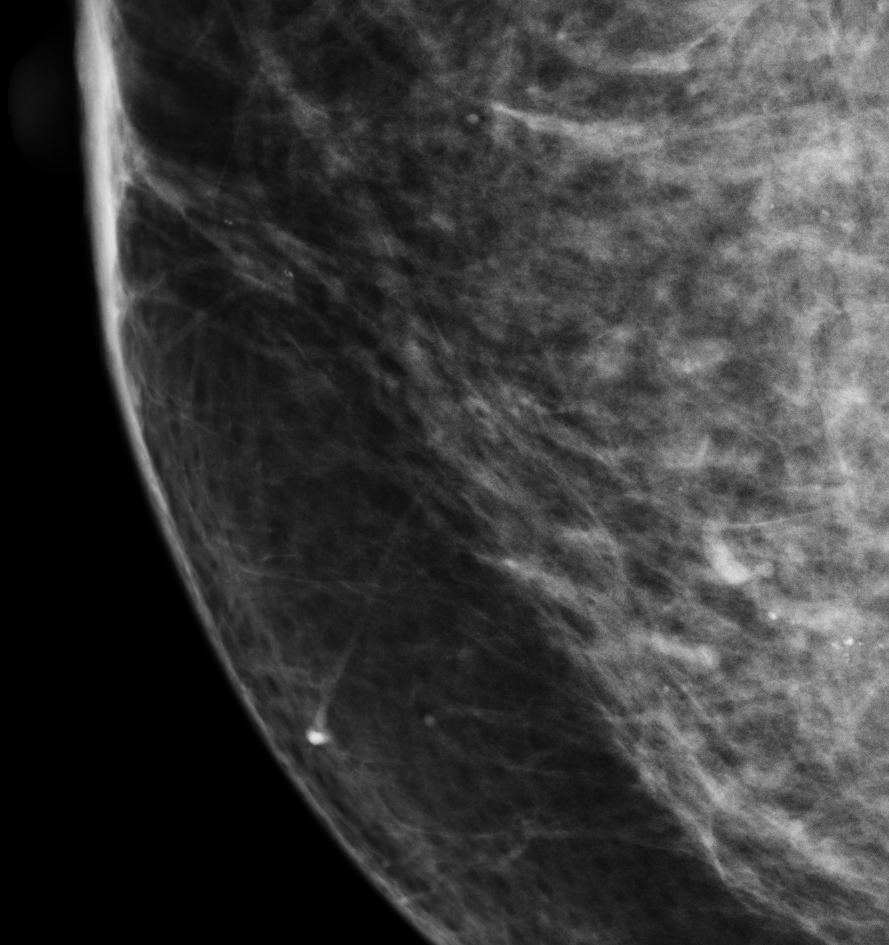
Cropped detail of a digital mammogram.
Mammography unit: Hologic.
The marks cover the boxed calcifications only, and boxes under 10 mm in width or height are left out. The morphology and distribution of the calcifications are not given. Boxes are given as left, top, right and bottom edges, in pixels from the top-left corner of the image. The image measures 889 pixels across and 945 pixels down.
The radiologists marked calcifications: (left=117, top=132, right=321, bottom=315).